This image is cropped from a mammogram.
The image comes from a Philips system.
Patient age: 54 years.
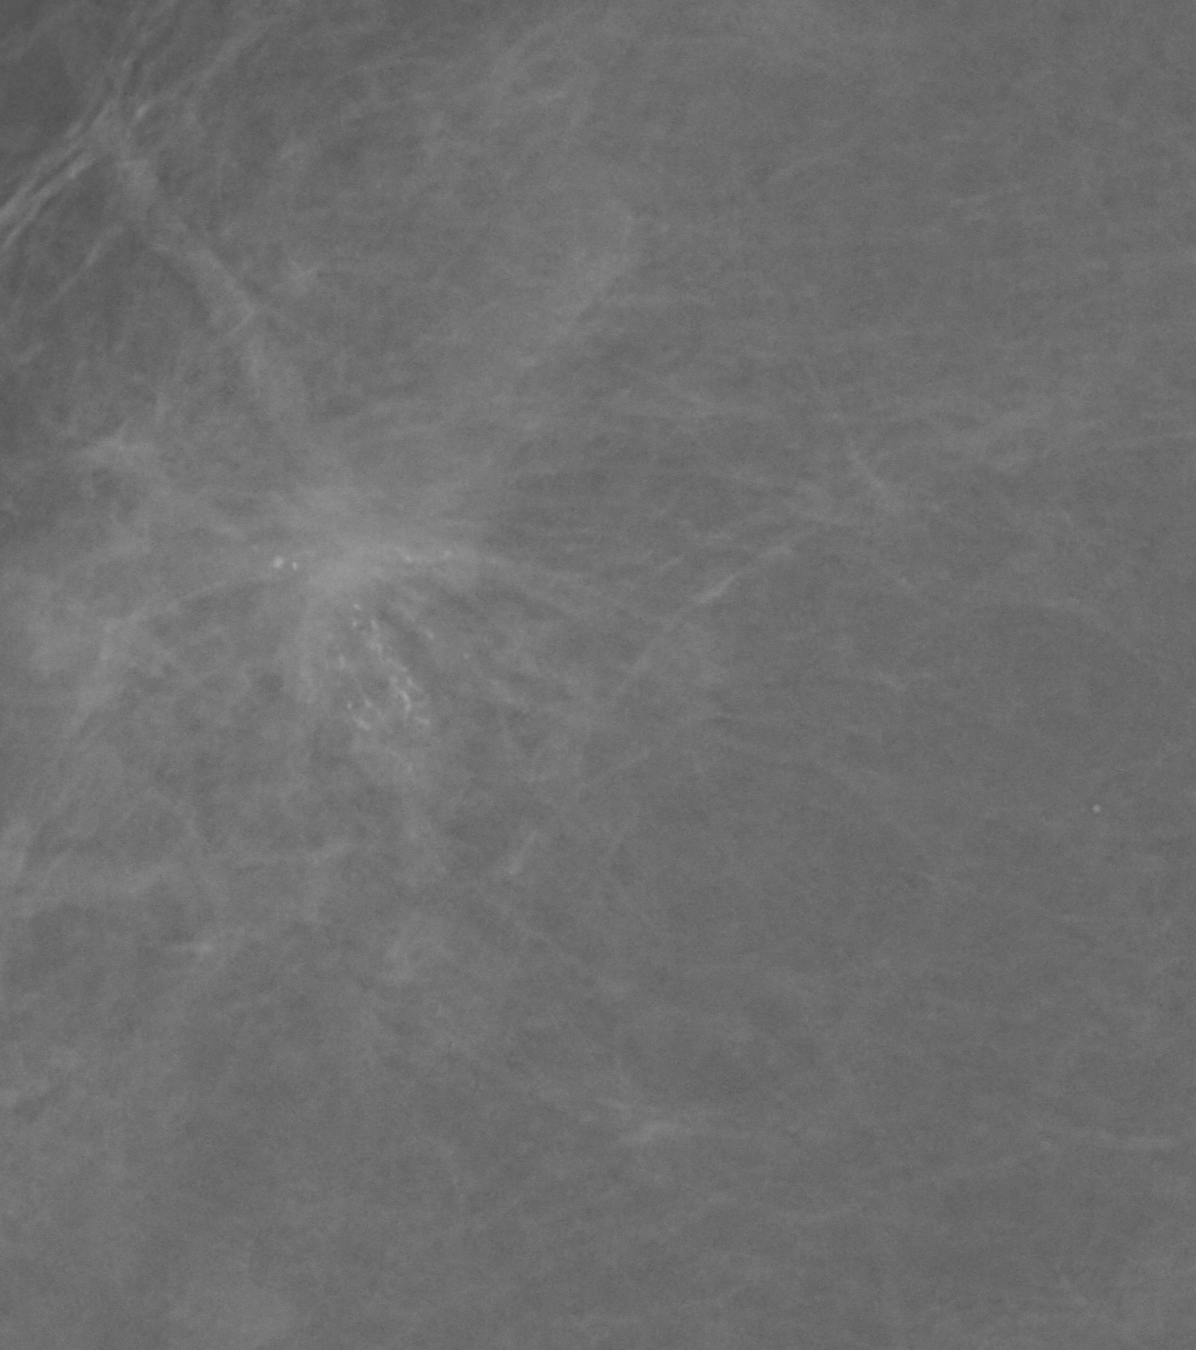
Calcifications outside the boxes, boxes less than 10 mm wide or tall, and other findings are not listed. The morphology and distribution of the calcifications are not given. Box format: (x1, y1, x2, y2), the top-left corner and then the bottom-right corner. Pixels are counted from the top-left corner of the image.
The radiologists marked calcifications: (266, 534, 503, 796).